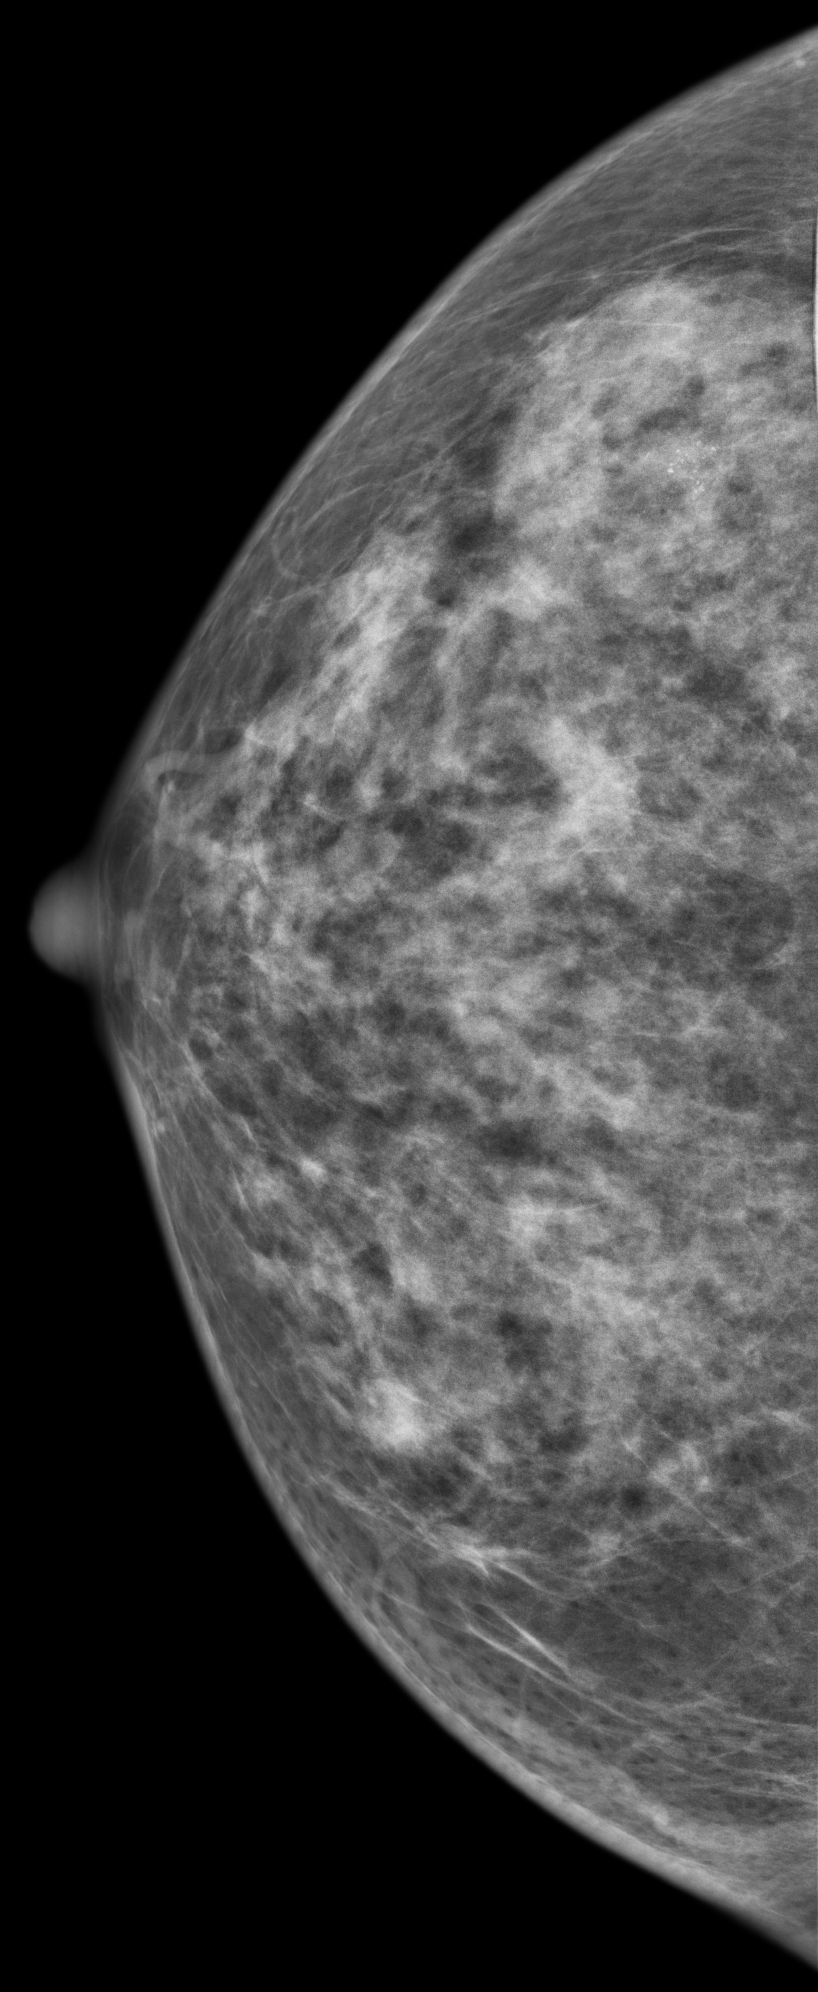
Craniocaudal (CC) view, right breast, digital mammogram.
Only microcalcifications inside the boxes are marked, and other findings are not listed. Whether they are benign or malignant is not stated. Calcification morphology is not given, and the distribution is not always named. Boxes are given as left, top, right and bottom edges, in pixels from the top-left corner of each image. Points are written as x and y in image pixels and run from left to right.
The radiologists marked a microcalcification cluster in image 1: {"left": 639, "top": 417, "right": 742, "bottom": 515}.
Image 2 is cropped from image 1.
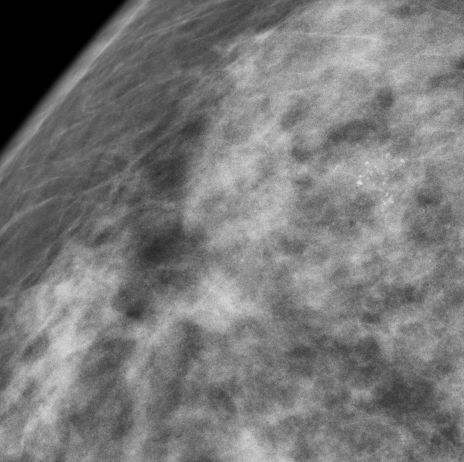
In image 2, one box marks a microcalcification cluster, at {"left": 328, "top": 129, "right": 431, "bottom": 227}.
9 individual microcalcifications are marked in image 2: {"x": 359, "y": 182}, {"x": 360, "y": 176}, {"x": 367, "y": 163}, {"x": 383, "y": 183}, {"x": 384, "y": 203}, {"x": 386, "y": 194}, {"x": 387, "y": 155}, {"x": 390, "y": 200}, {"x": 402, "y": 160}.